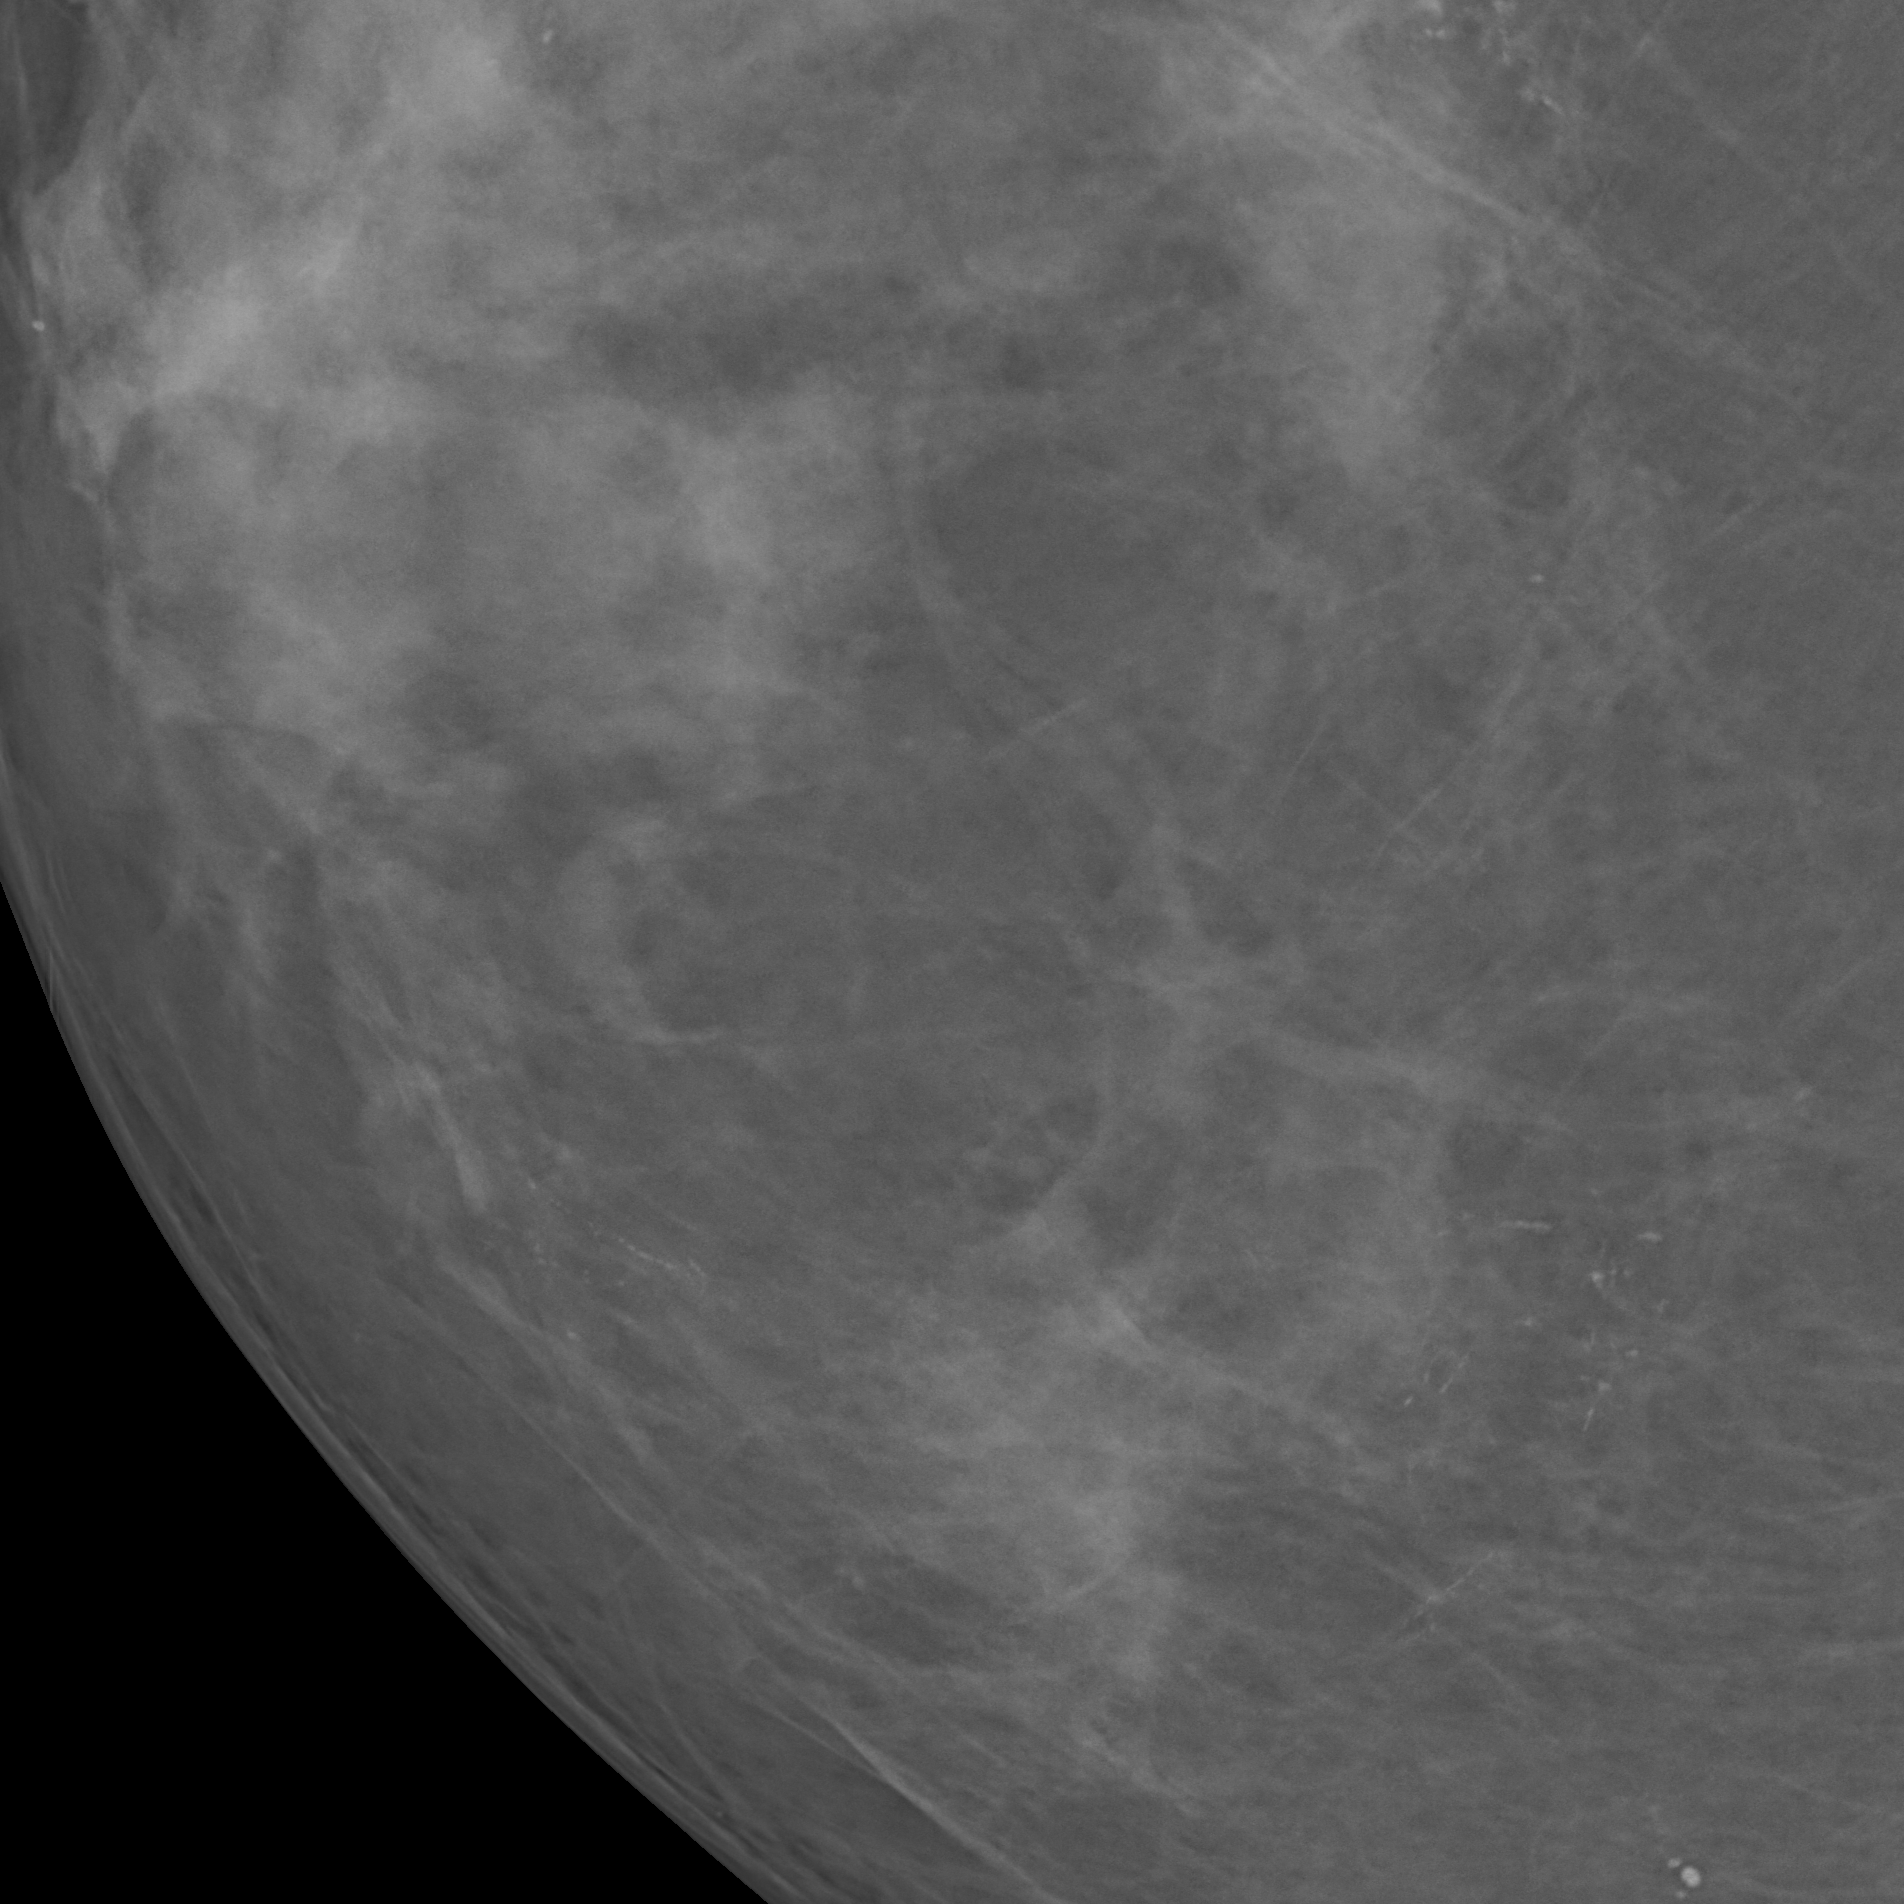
Close-up crop from a mammogram.
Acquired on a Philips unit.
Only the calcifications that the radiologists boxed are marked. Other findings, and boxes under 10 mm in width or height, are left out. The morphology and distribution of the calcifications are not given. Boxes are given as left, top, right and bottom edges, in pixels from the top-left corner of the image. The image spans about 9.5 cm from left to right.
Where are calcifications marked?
The radiologists marked microcalcifications: (left=339, top=996, right=1830, bottom=1570).
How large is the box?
The box measures about 75 x 29 mm (width x height).